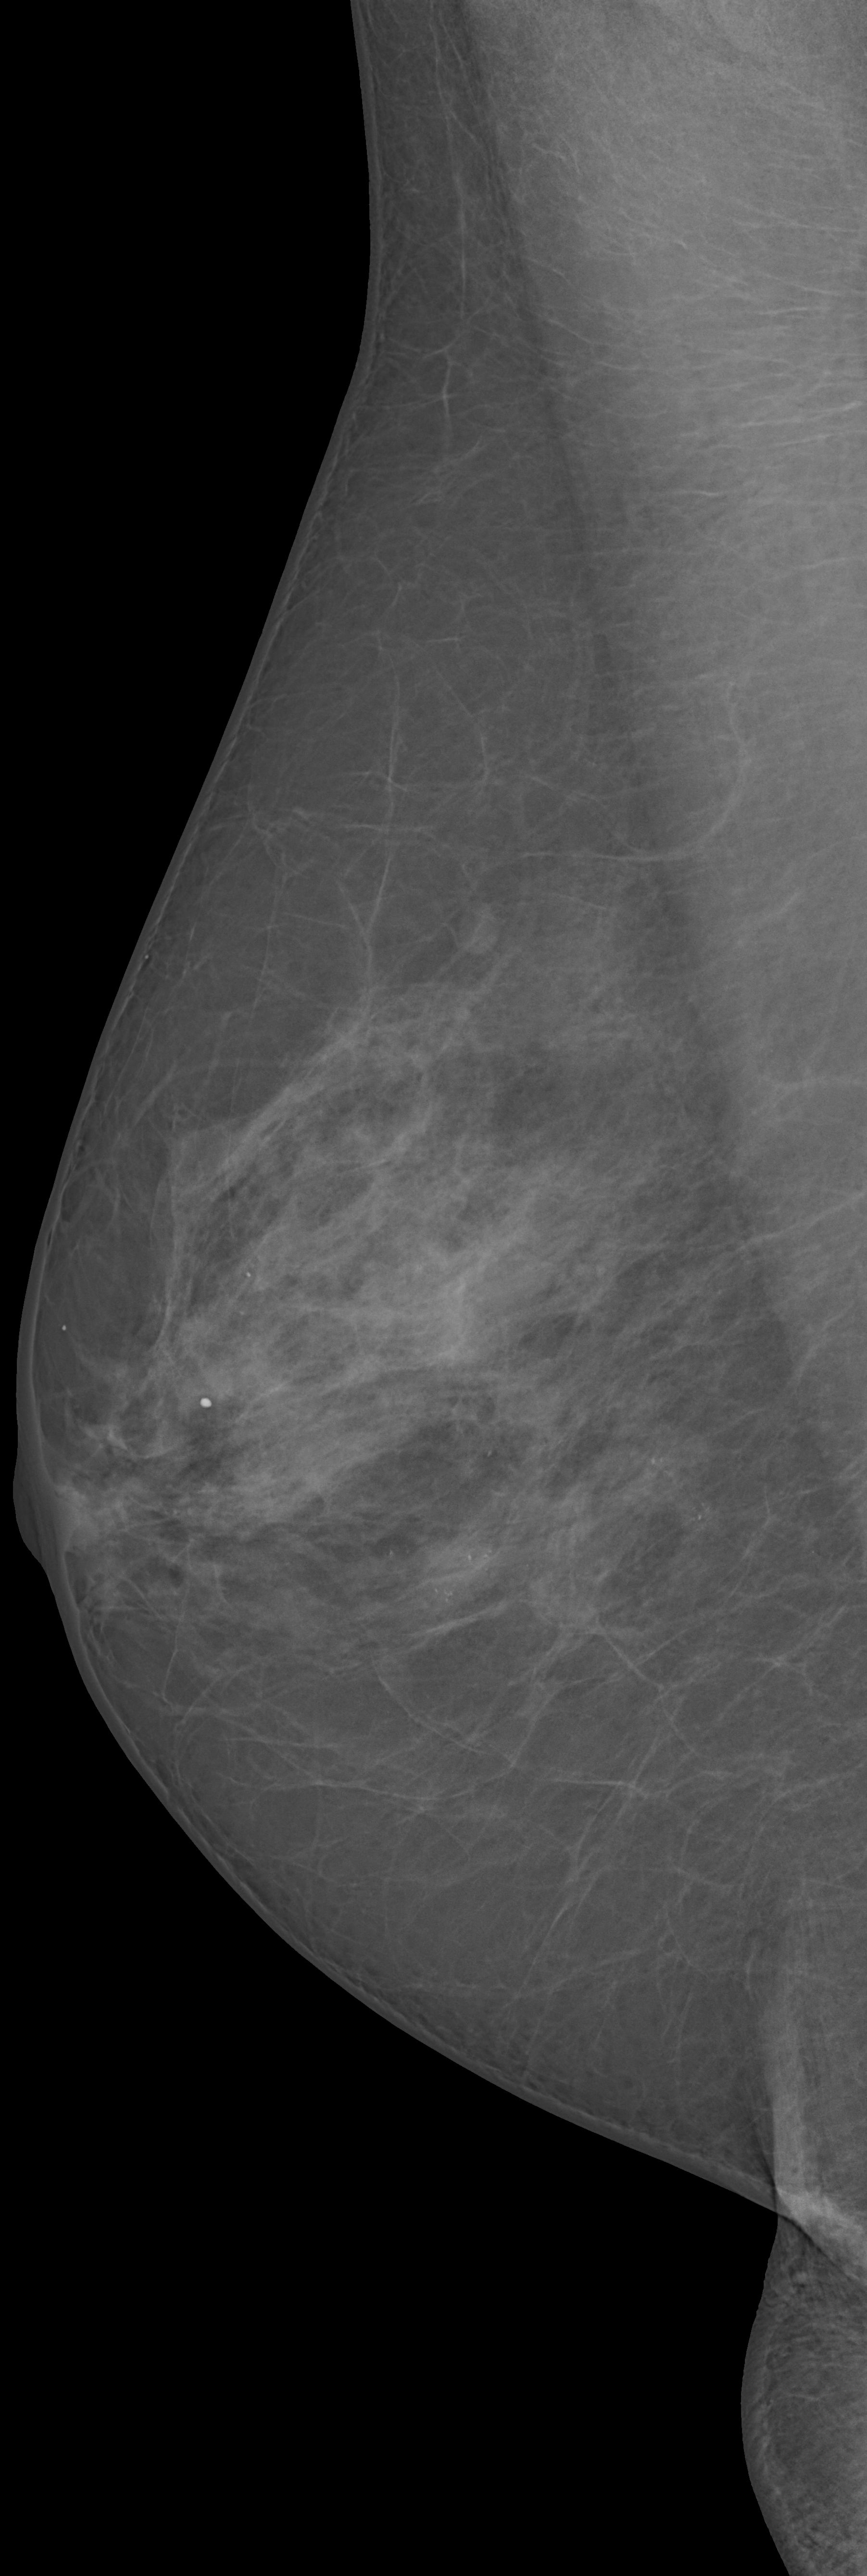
Digital mammography, right breast, mediolateral oblique projection.
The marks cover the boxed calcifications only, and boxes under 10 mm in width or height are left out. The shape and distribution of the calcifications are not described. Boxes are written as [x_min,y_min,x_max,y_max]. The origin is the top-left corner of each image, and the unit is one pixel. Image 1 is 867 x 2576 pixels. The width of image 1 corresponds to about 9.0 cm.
The radiologists marked microcalcifications in image 1: [417,1451,722,1615].
Size of the box: about 32 x 17 mm (width x height).
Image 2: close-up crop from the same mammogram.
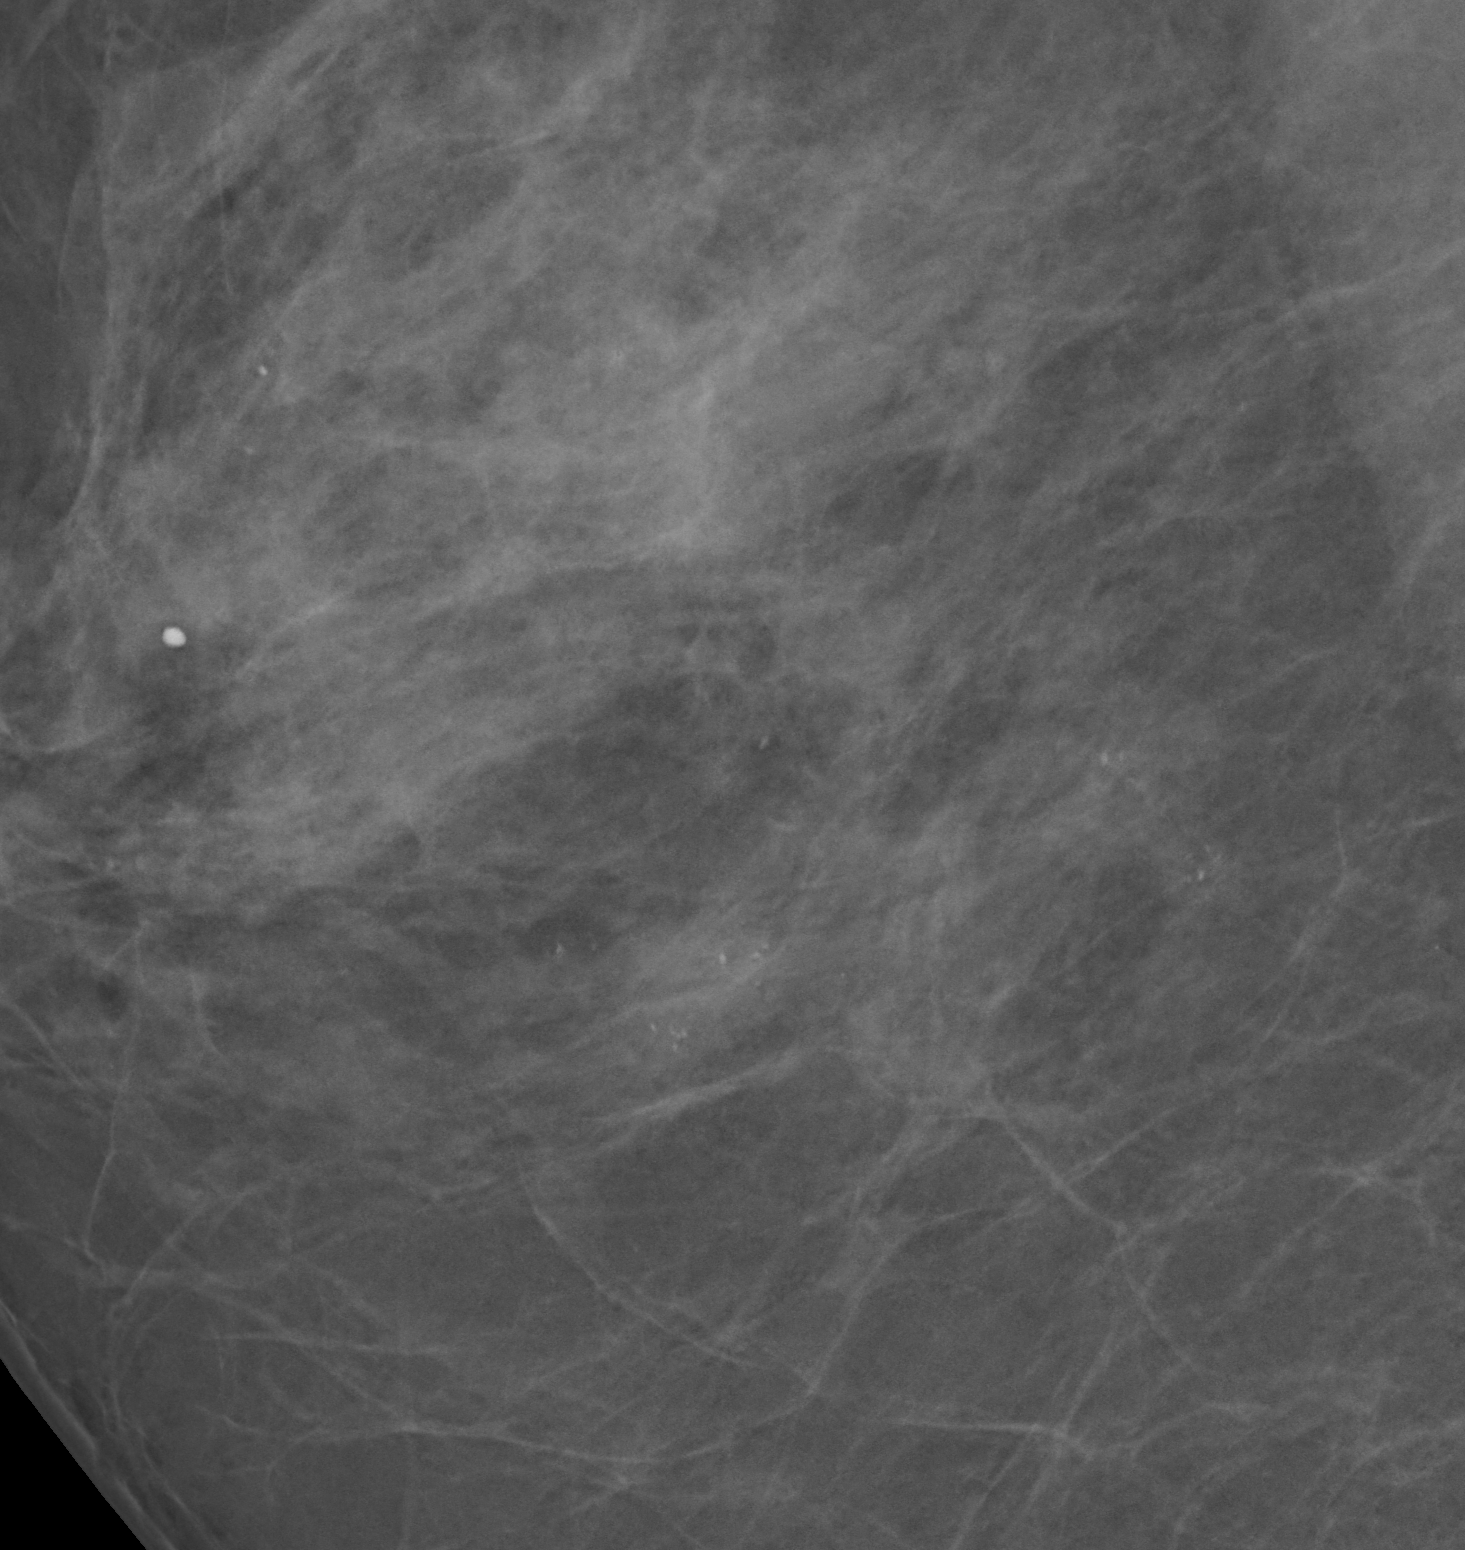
The marked calcifications lie within [613,738,1247,1079] in image 2.